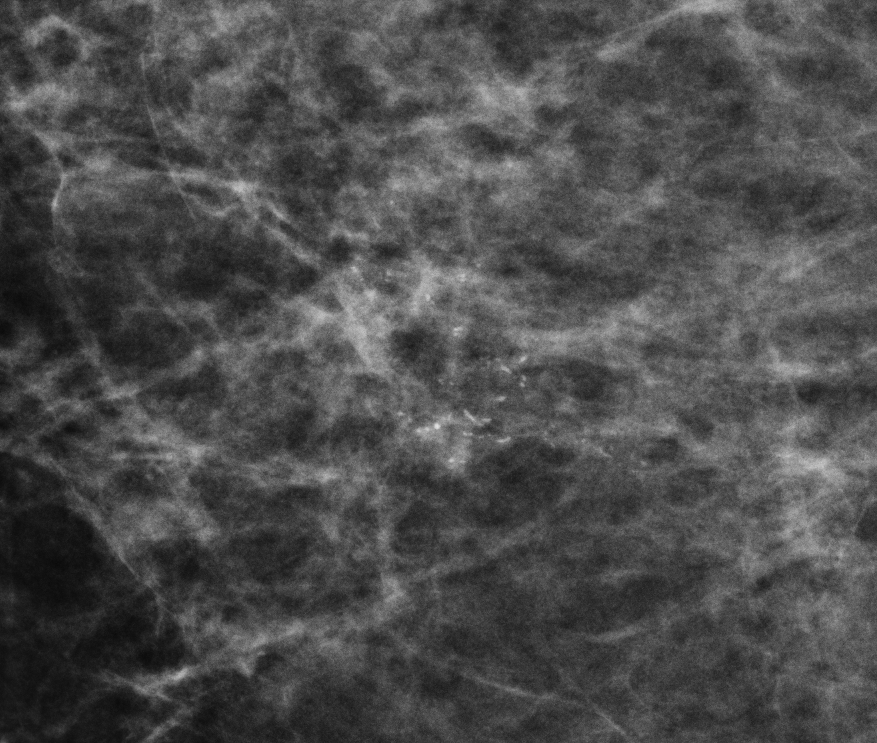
This image is cropped from a mammogram.
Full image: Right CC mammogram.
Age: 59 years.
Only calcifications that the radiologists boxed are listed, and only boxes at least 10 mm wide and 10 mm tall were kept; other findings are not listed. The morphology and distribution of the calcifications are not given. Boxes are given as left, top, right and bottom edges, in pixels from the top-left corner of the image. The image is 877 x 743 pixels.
{"finding": "calcifications", "boxes": [{"left": 304, "top": 241, "right": 620, "bottom": 500}]}